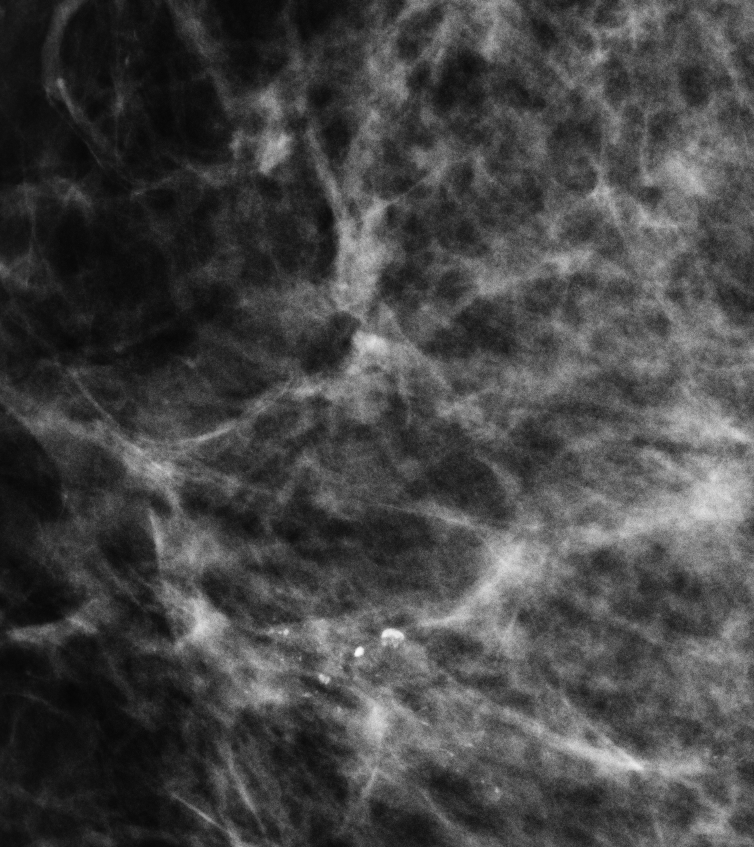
Part of a mammogram, cropped from the full view.
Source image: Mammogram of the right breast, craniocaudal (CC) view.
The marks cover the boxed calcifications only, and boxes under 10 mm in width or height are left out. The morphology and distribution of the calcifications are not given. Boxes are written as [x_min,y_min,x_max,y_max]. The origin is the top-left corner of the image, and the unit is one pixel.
Marked: calcifications, at [226,575,523,814].